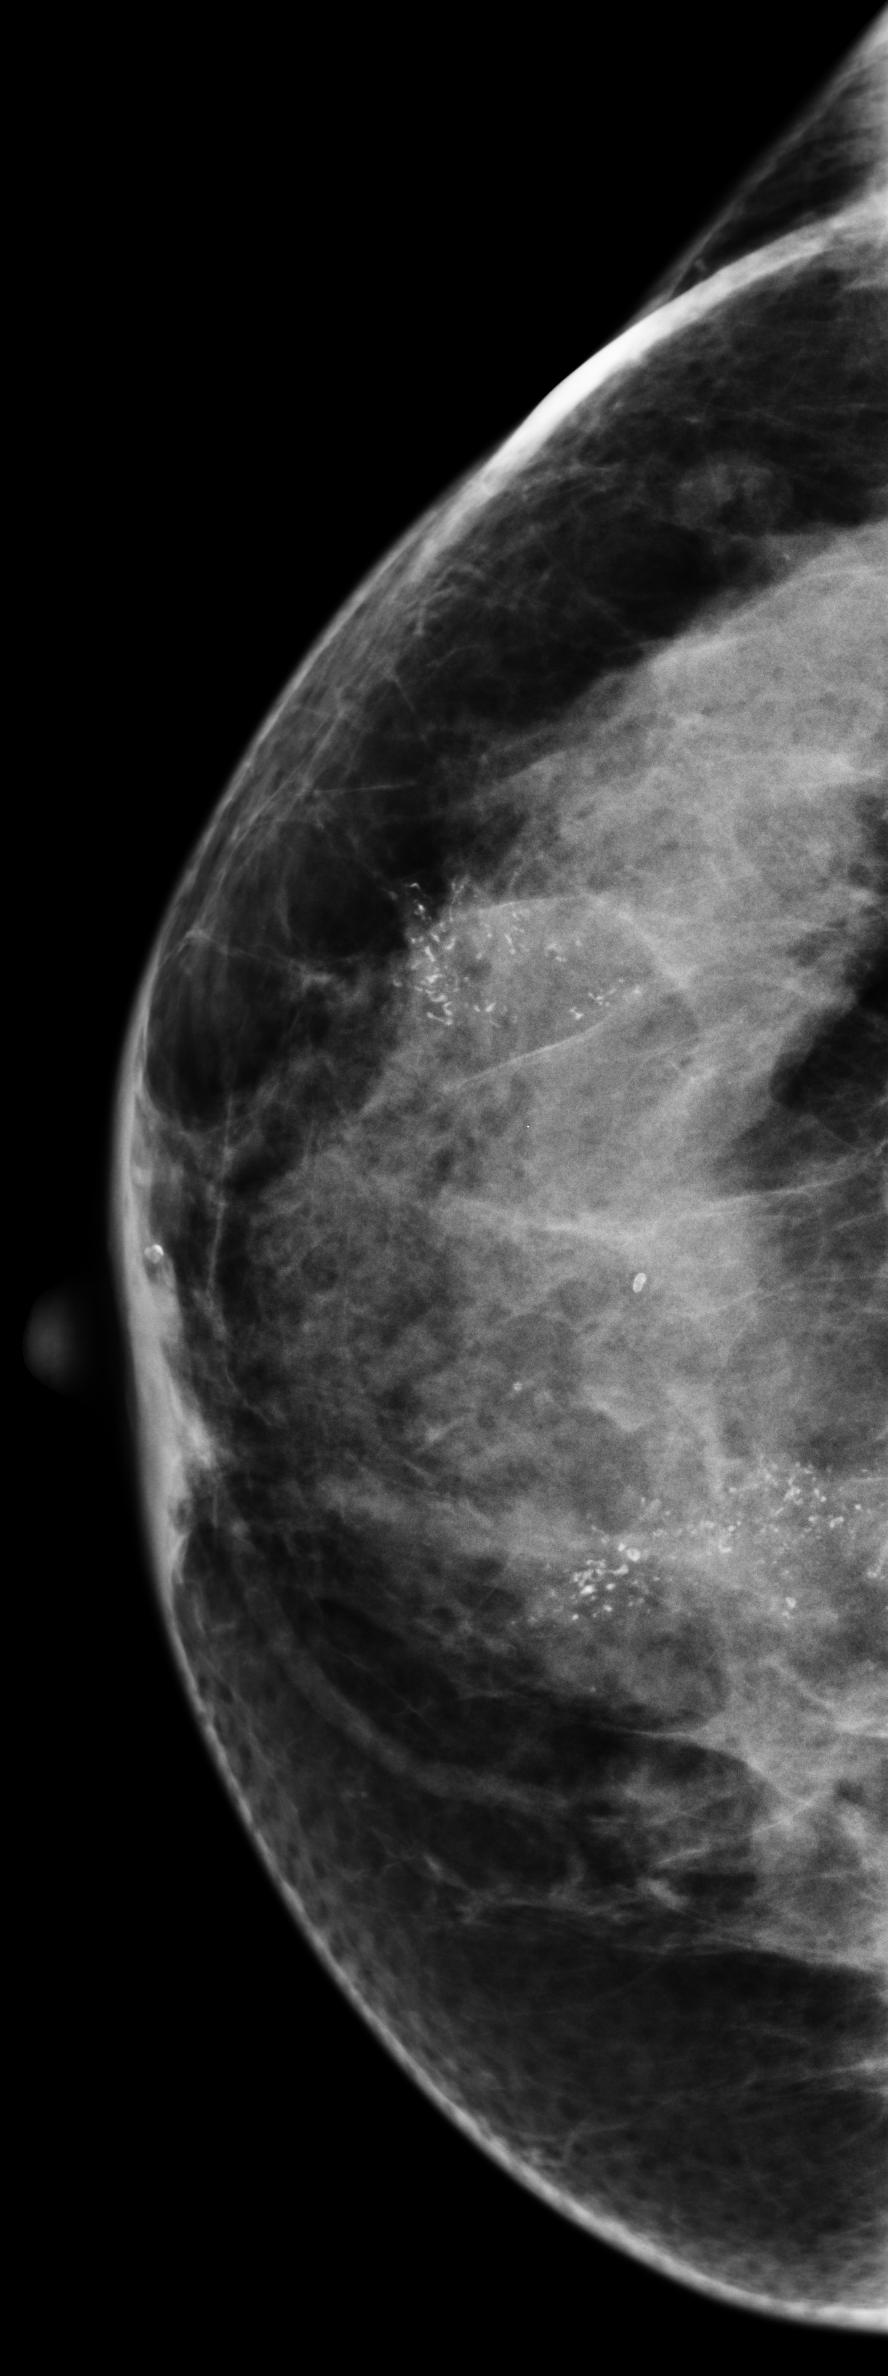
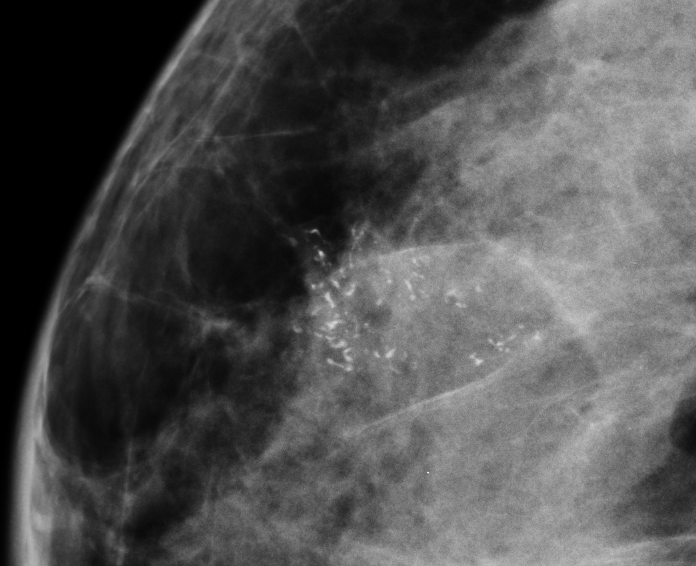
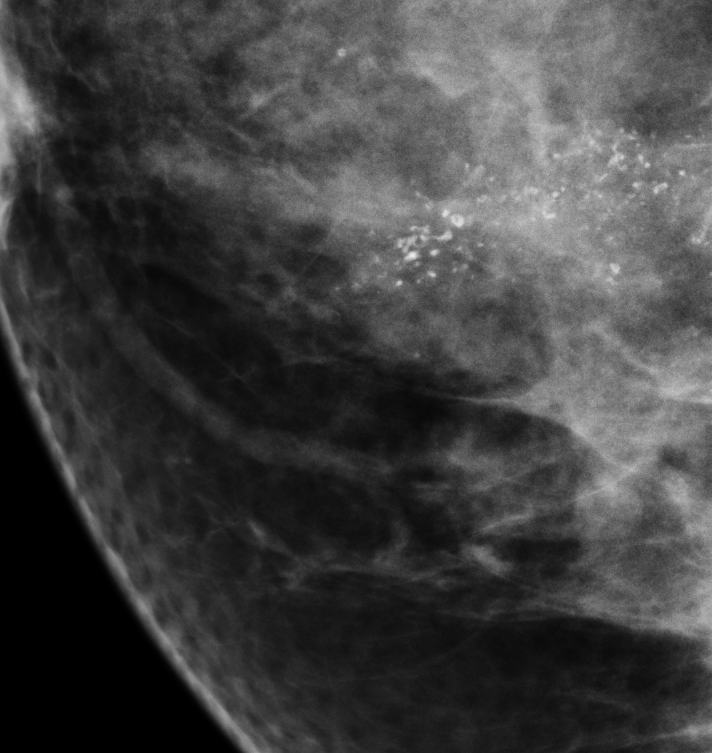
Digital mammography, right breast, CC projection.
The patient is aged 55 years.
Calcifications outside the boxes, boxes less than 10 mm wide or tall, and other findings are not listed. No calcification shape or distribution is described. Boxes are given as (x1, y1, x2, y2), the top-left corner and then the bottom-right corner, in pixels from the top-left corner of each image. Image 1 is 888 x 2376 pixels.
Marked microcalcifications in image 1: (375, 822, 651, 1090); (485, 1417, 887, 1658)
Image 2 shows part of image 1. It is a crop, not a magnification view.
Marked microcalcifications in image 2: (275, 168, 551, 436)
Image 2 contains the first of the boxes listed for image 1.
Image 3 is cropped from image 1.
Marked microcalcifications in image 3: (309, 83, 711, 324)
Image 3 contains the second of the boxes listed for image 1.